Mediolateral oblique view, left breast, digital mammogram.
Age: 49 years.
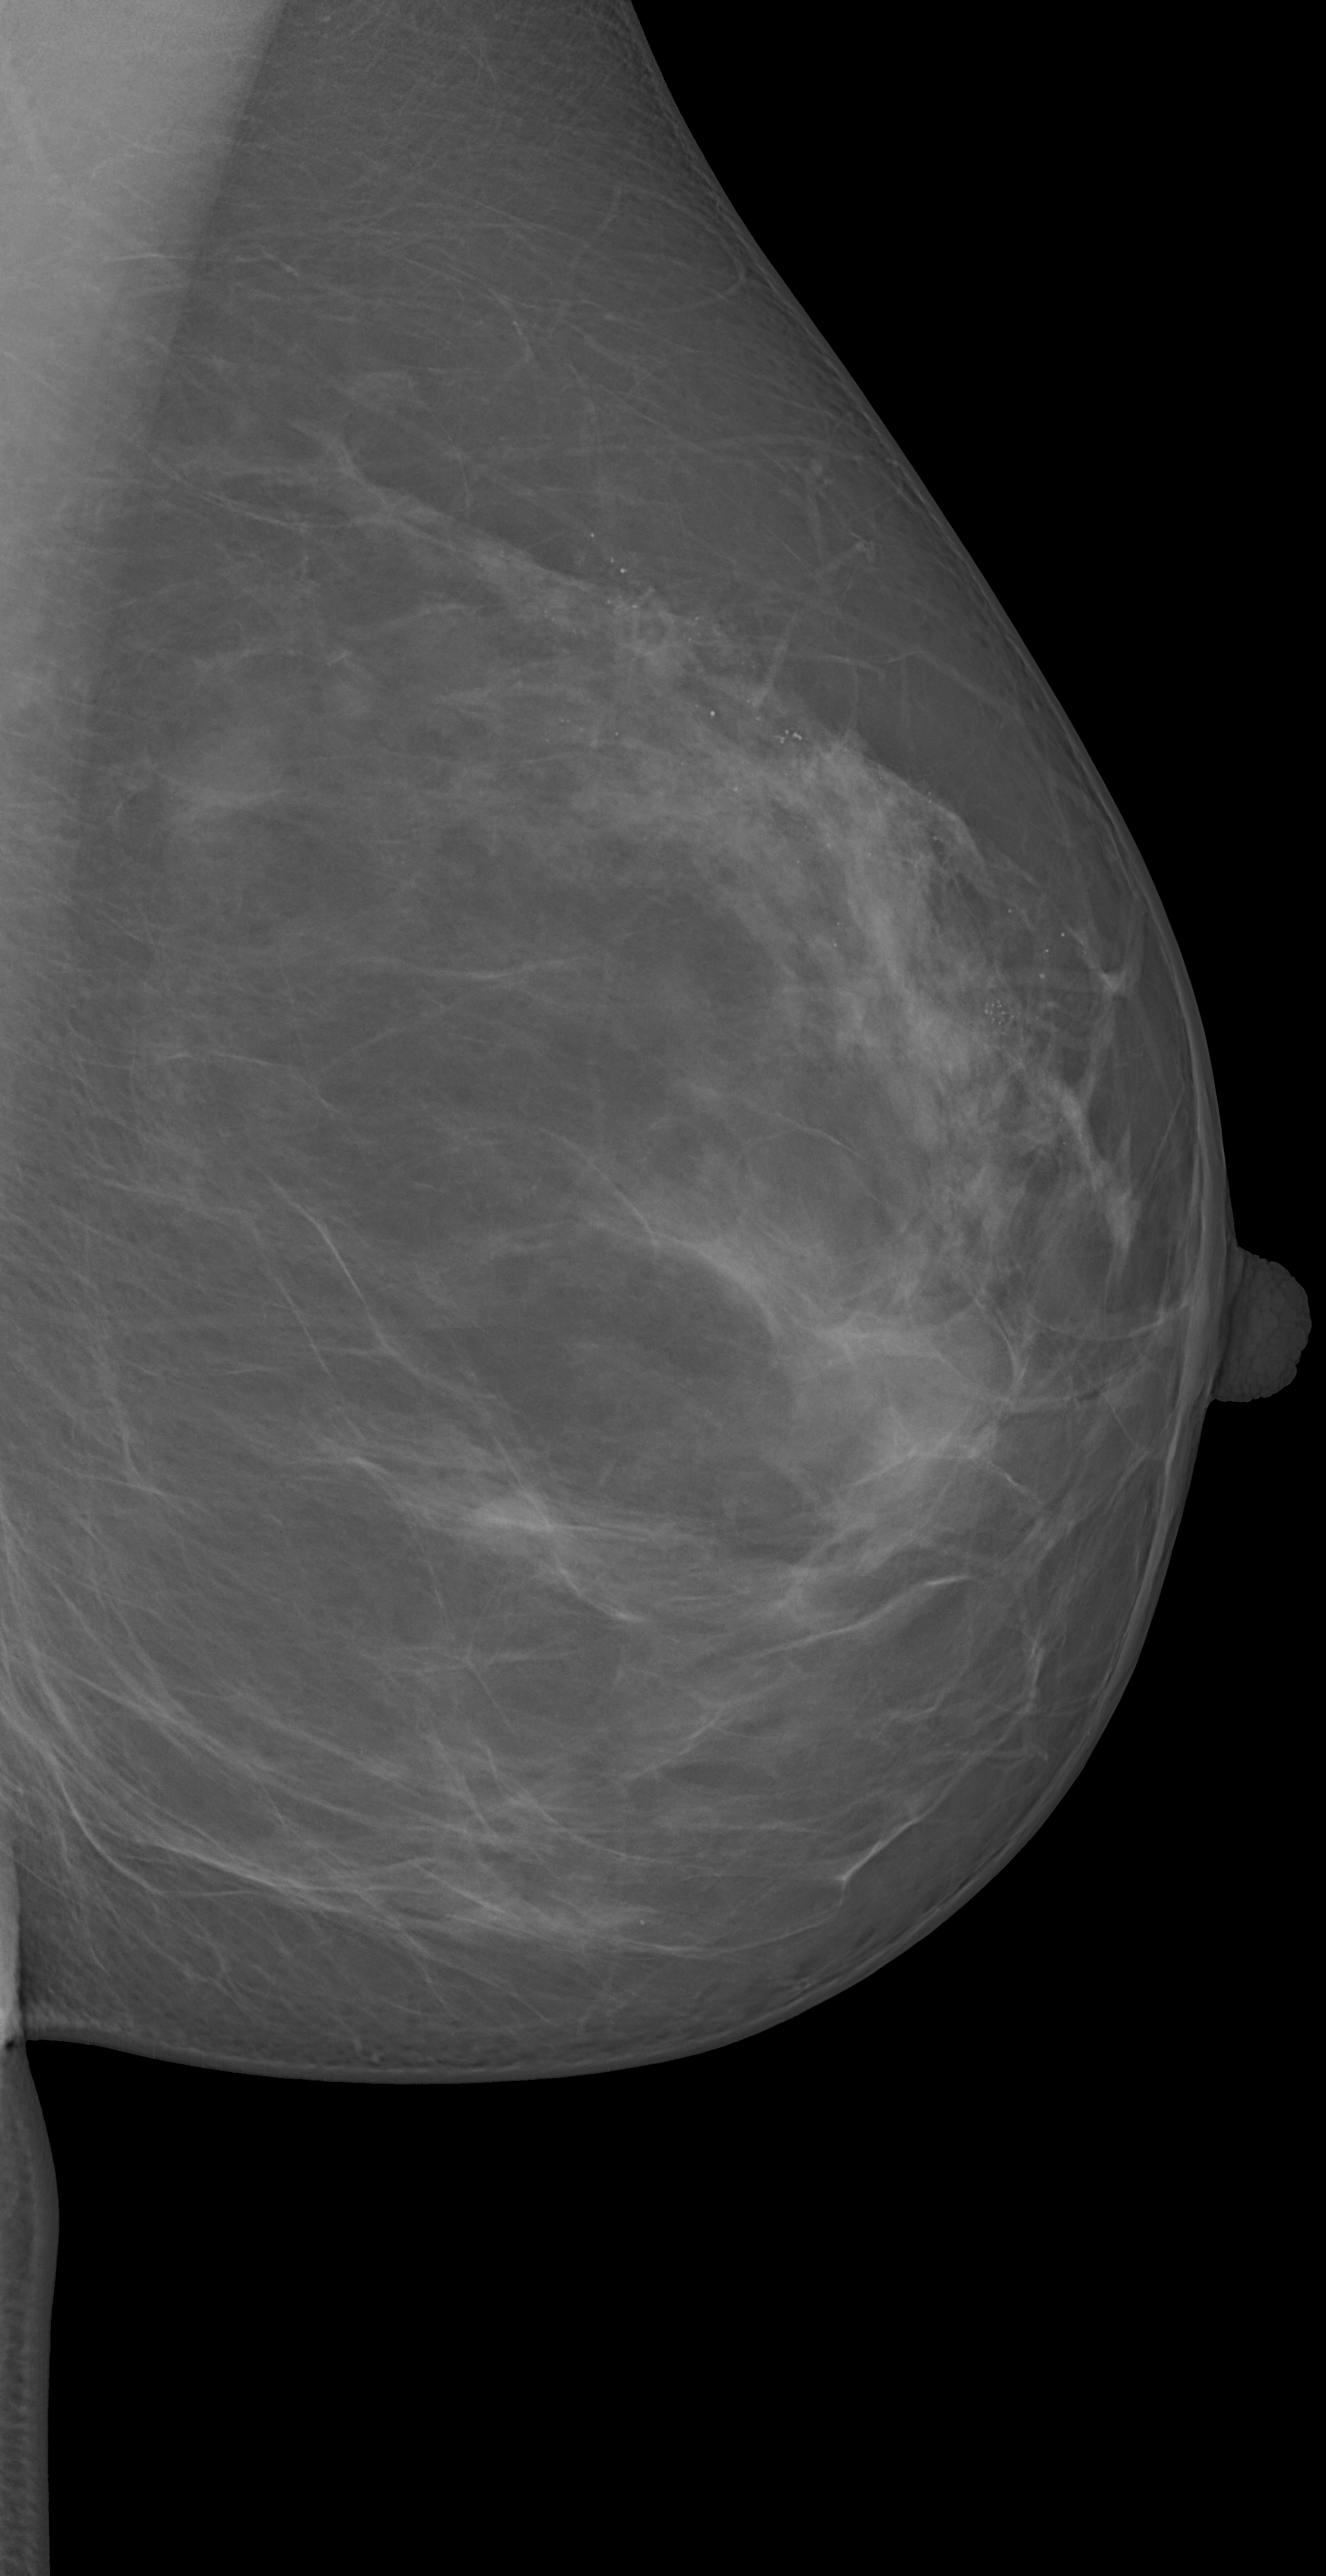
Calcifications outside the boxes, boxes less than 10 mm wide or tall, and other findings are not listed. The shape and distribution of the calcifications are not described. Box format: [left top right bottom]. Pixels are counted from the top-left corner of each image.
Marked in image 1: calcifications, at [536 524 1058 1062].
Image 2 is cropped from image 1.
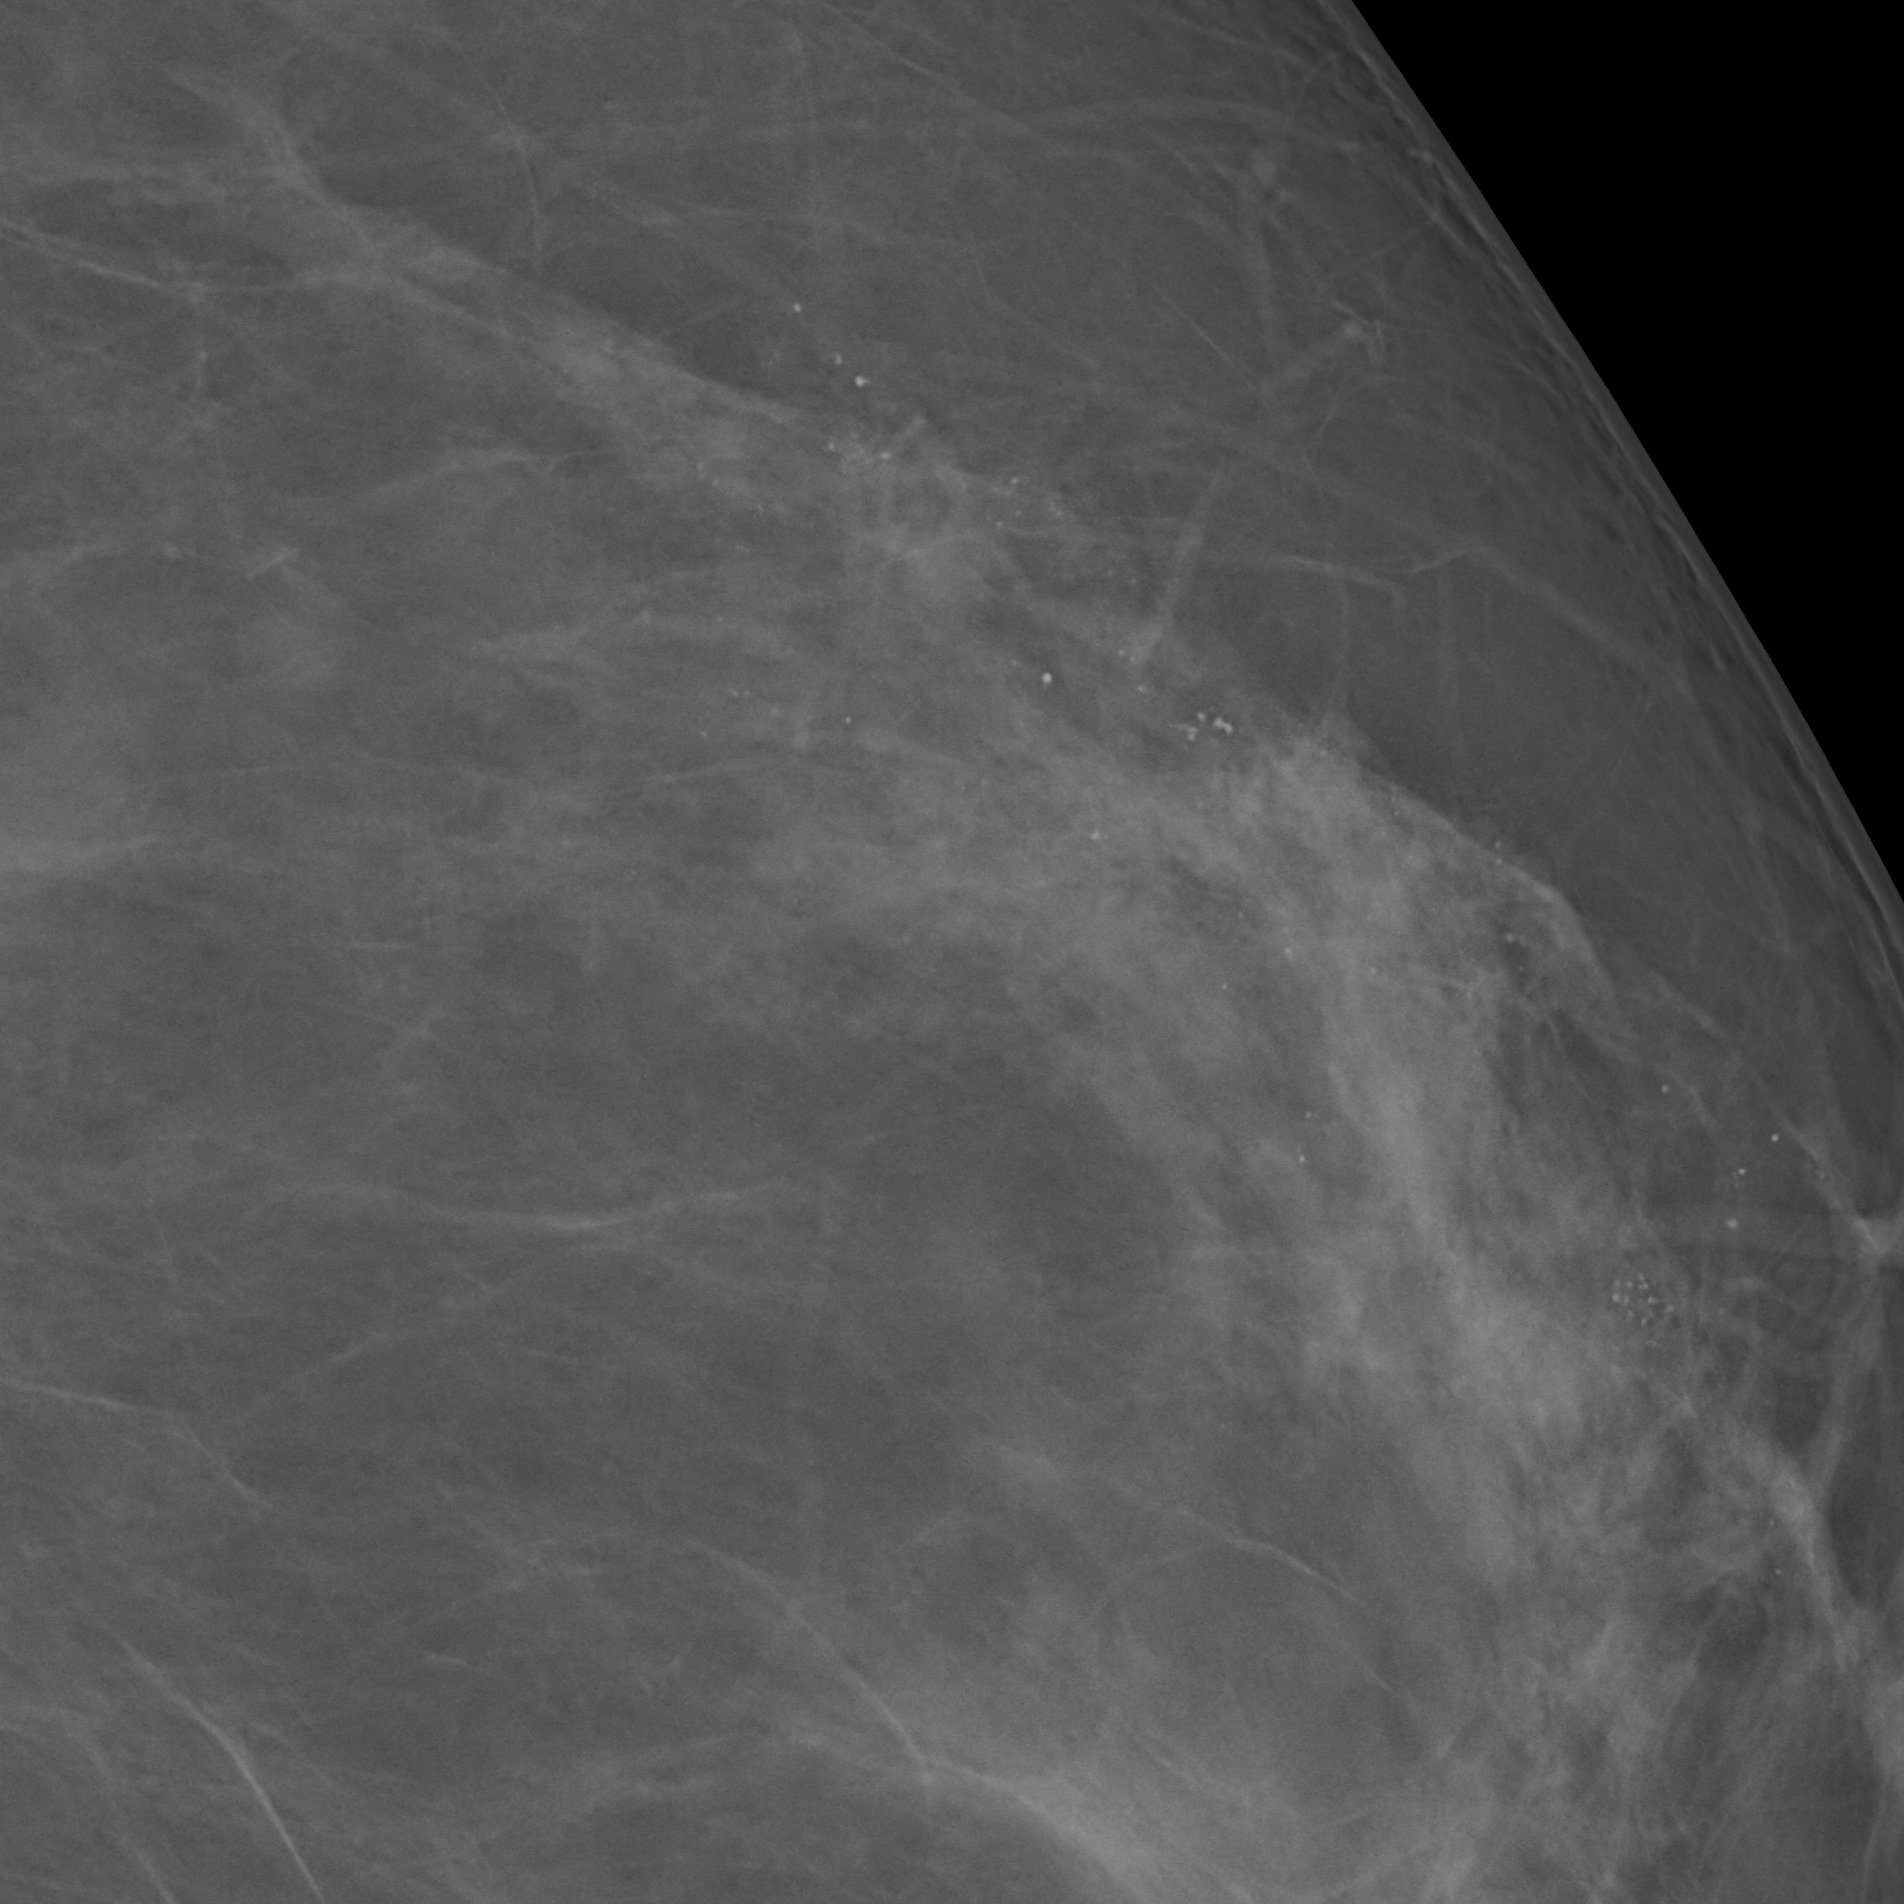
The marked calcifications lie within [680 285 1764 1403] in image 2.